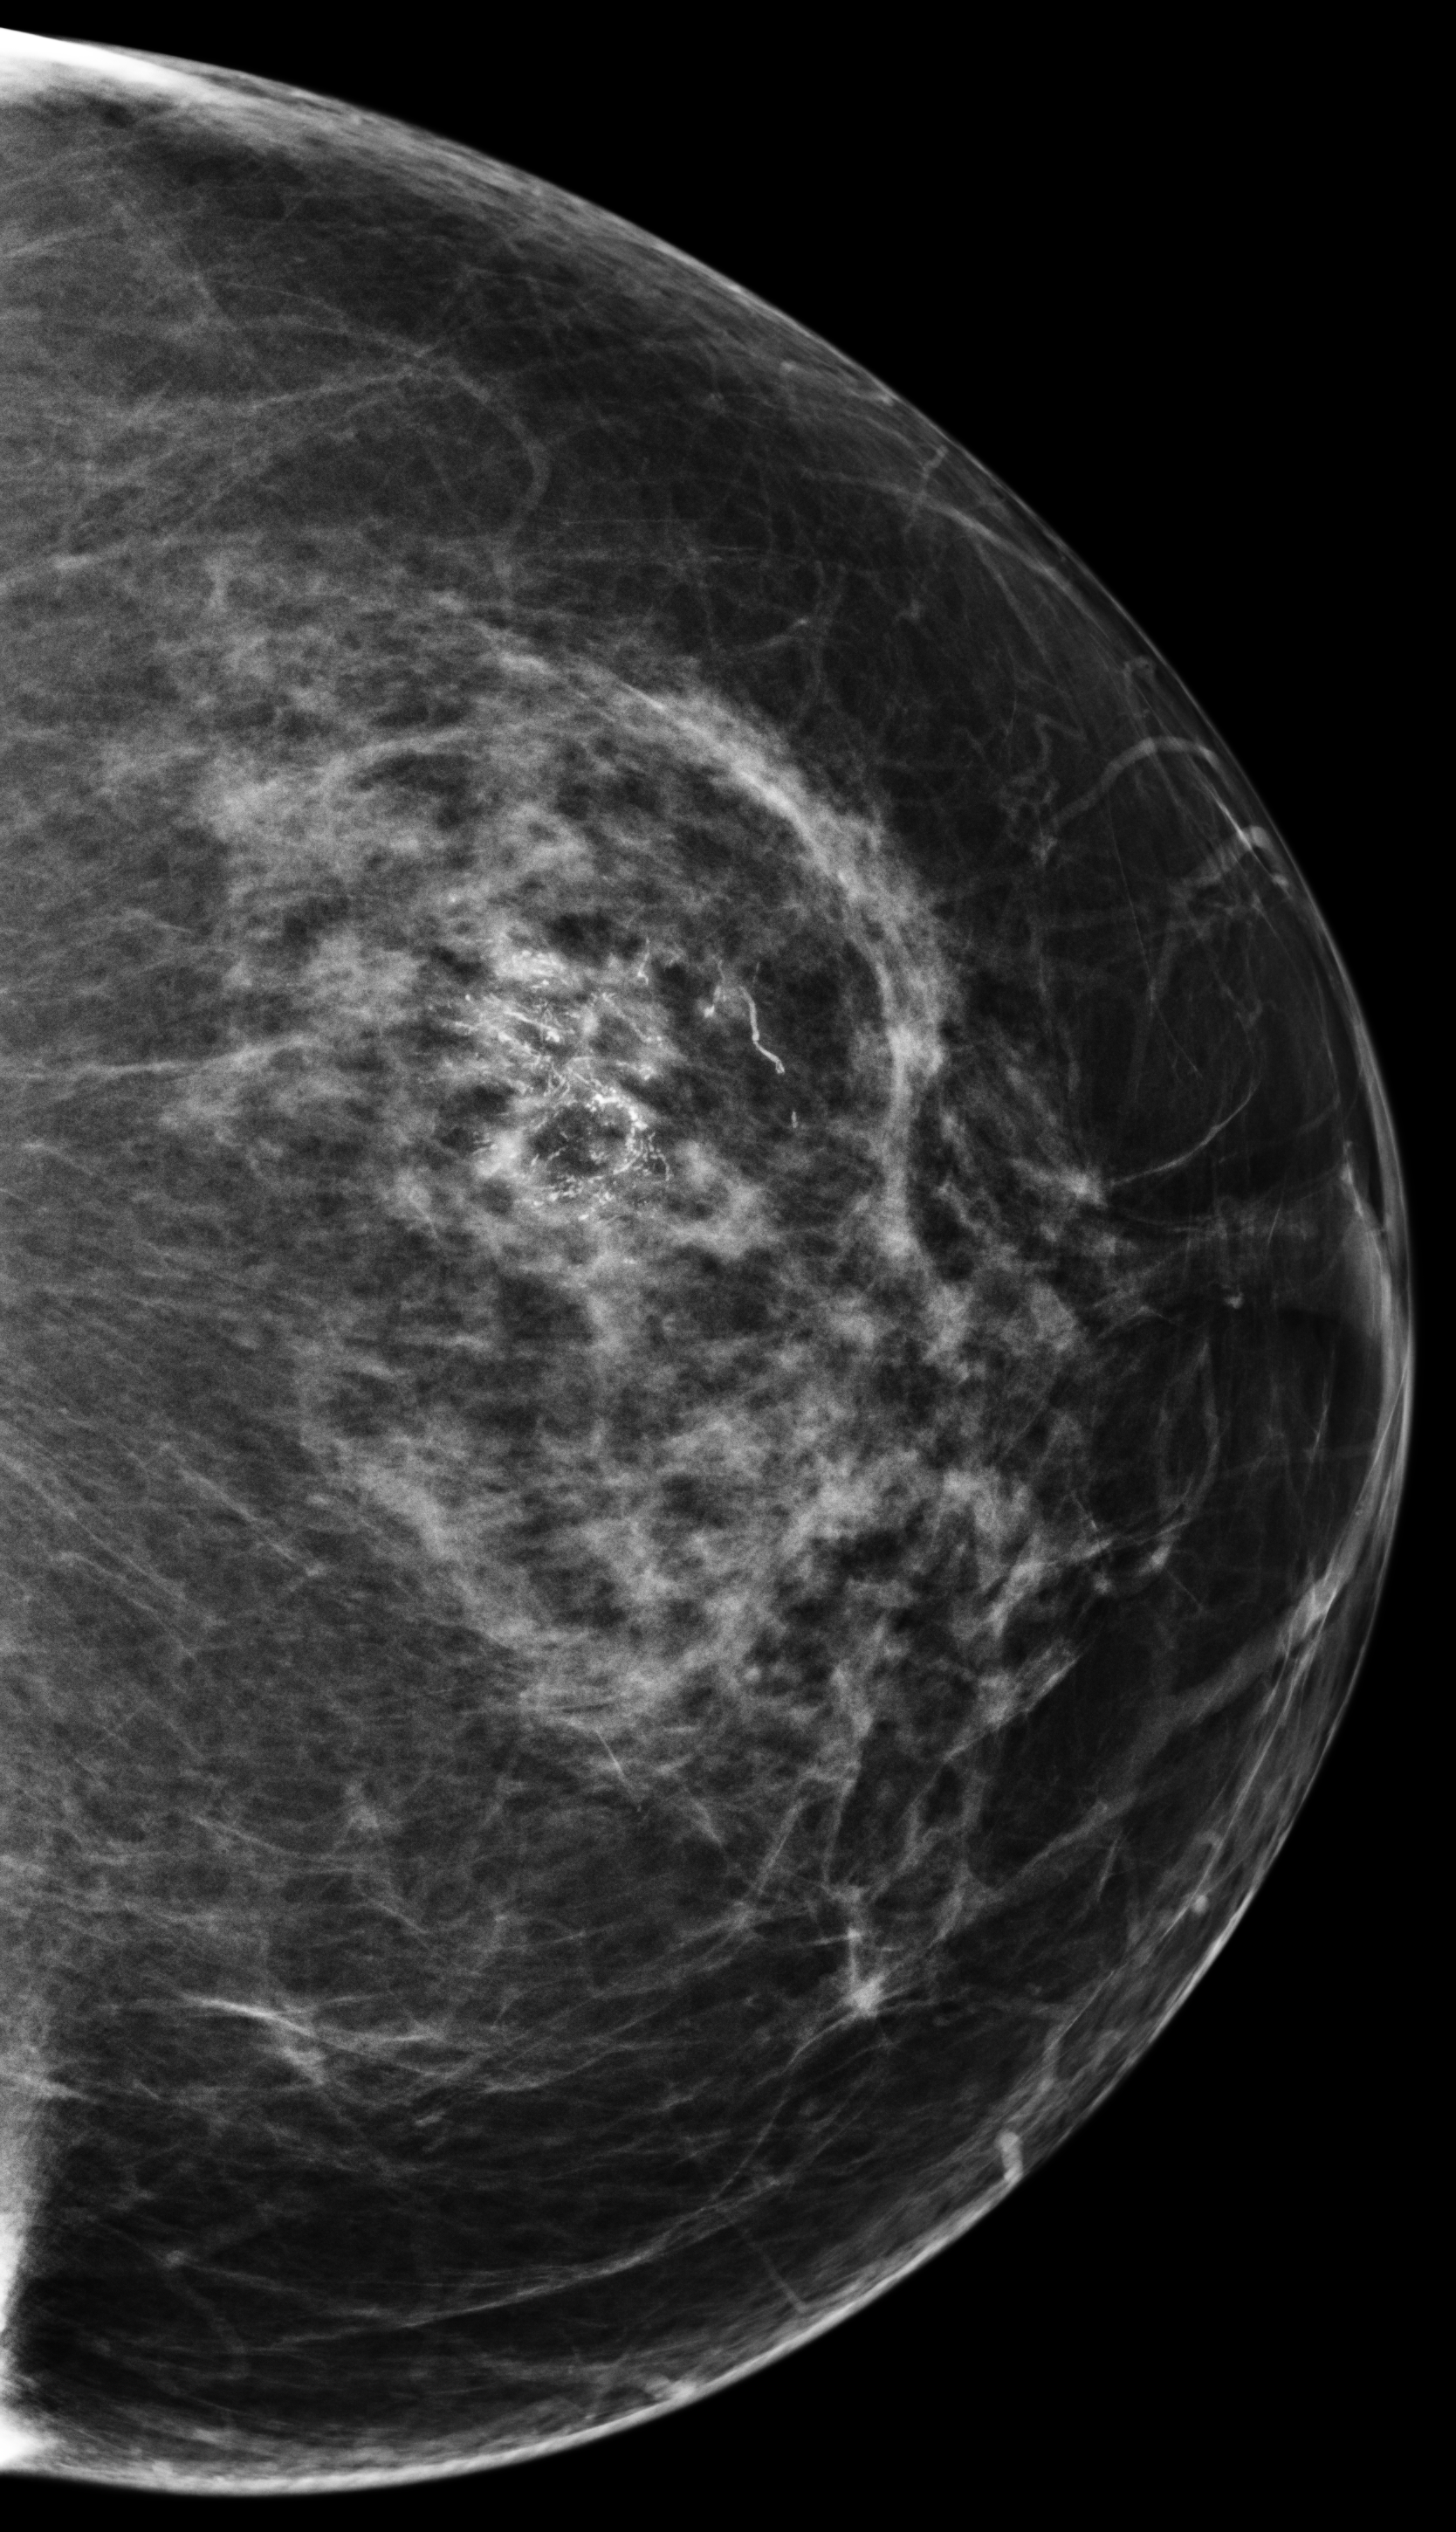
Left craniocaudal mammogram.
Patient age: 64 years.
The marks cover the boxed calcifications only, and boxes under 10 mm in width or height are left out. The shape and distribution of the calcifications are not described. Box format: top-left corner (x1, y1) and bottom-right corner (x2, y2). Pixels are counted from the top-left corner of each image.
The radiologists marked calcifications in image 1: {"x1": 401, "y1": 925, "x2": 795, "y2": 1287}.
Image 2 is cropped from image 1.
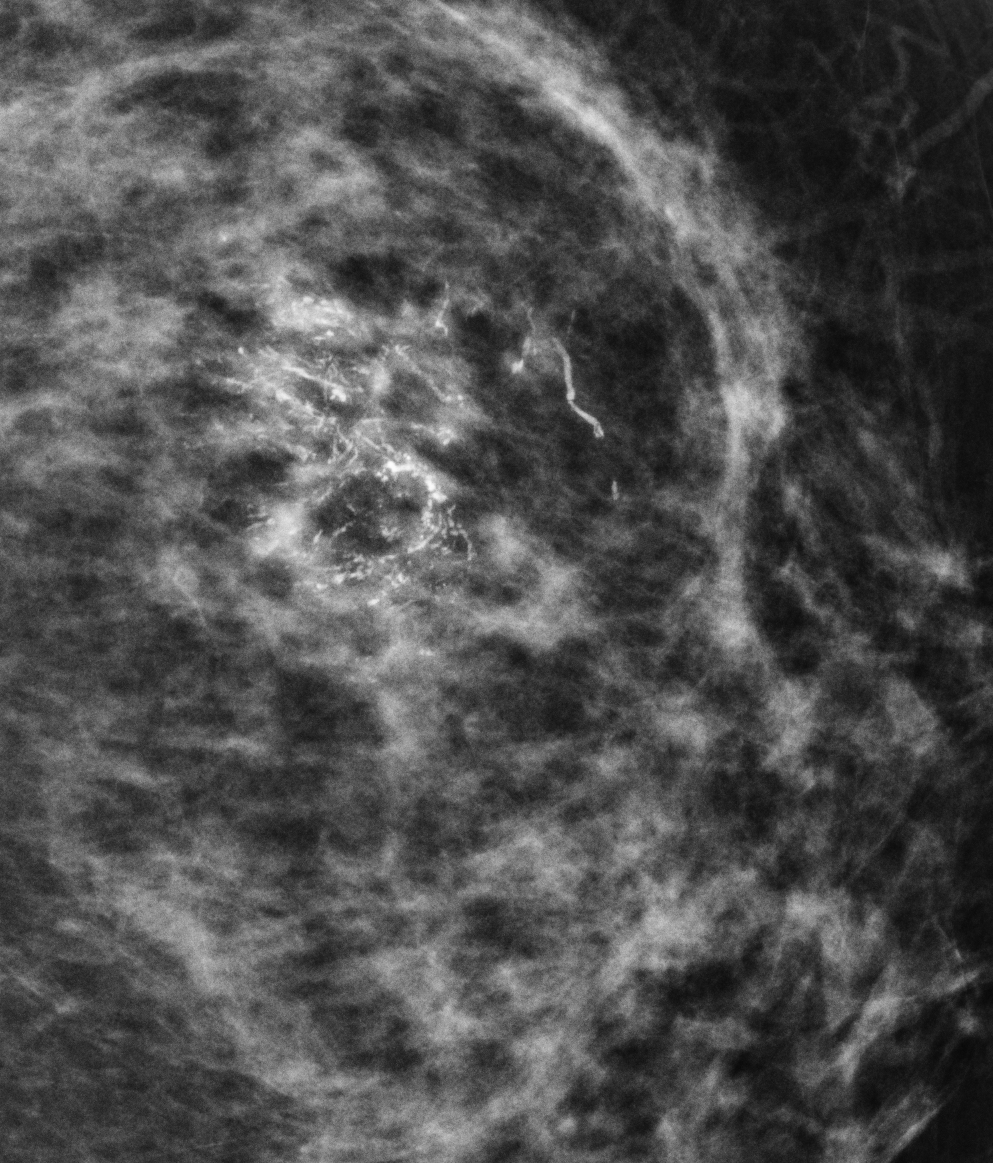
The radiologists marked calcifications in image 2: {"x1": 164, "y1": 268, "x2": 616, "y2": 682}.